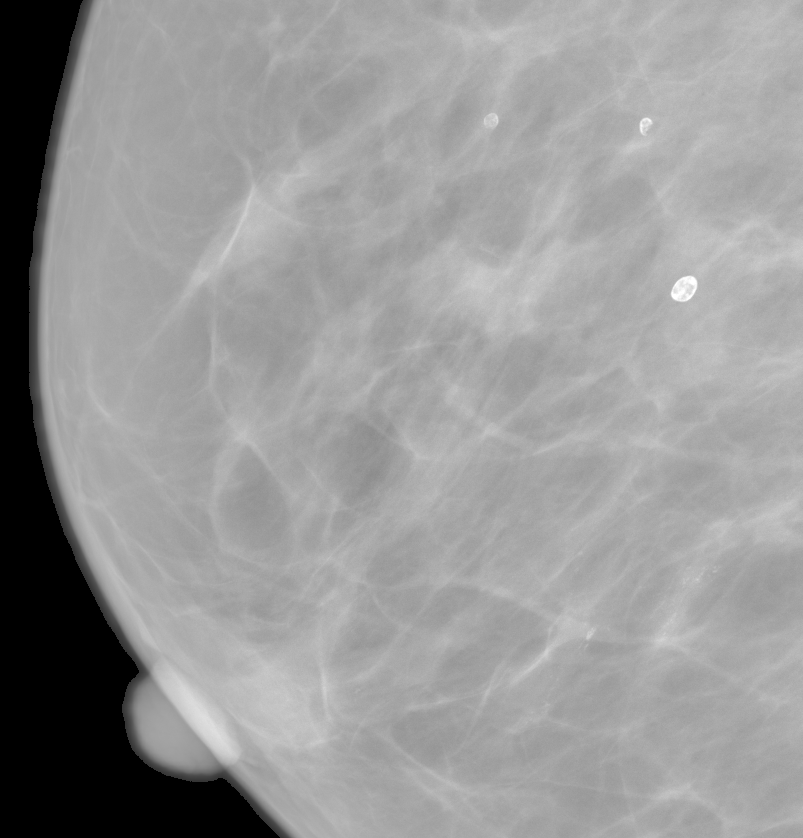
Cropped detail of a digital mammogram.
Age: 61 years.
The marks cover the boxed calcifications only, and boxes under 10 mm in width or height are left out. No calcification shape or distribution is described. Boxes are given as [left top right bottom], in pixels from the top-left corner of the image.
Microcalcifications are marked (one box): [474 543 774 725].